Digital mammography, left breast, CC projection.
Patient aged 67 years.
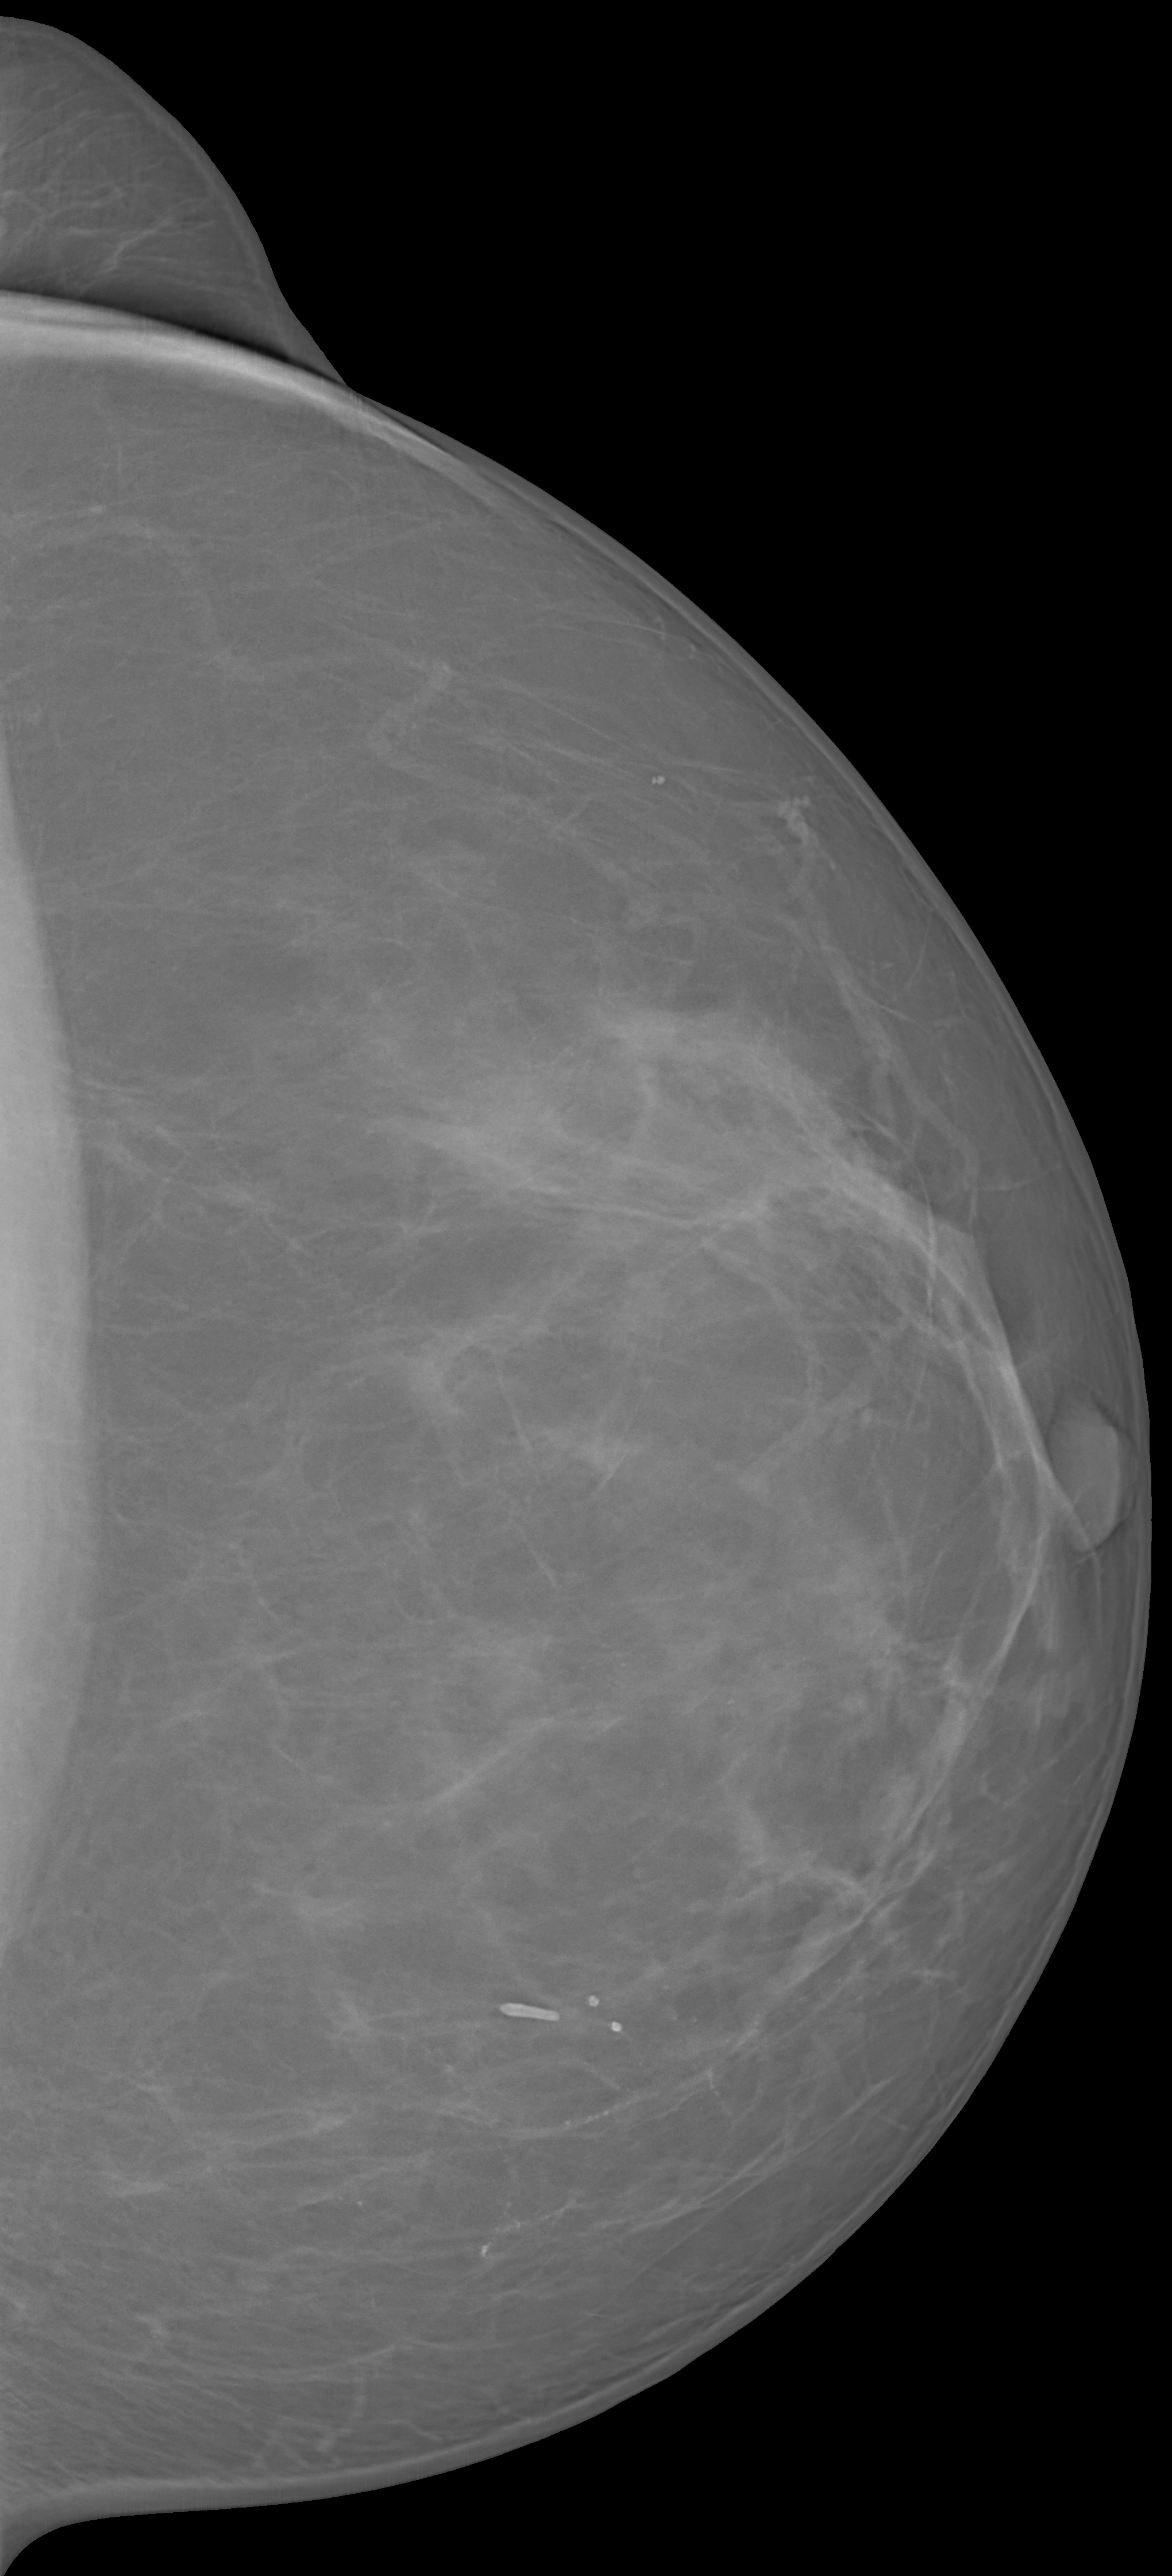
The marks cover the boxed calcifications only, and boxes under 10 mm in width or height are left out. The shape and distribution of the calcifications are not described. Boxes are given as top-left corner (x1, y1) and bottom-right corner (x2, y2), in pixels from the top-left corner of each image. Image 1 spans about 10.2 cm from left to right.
Marked in image 1: calcifications, at {"x1": 146, "y1": 1928, "x2": 929, "y2": 2300}.
Size of the box: about 68 x 32 mm (width x height).
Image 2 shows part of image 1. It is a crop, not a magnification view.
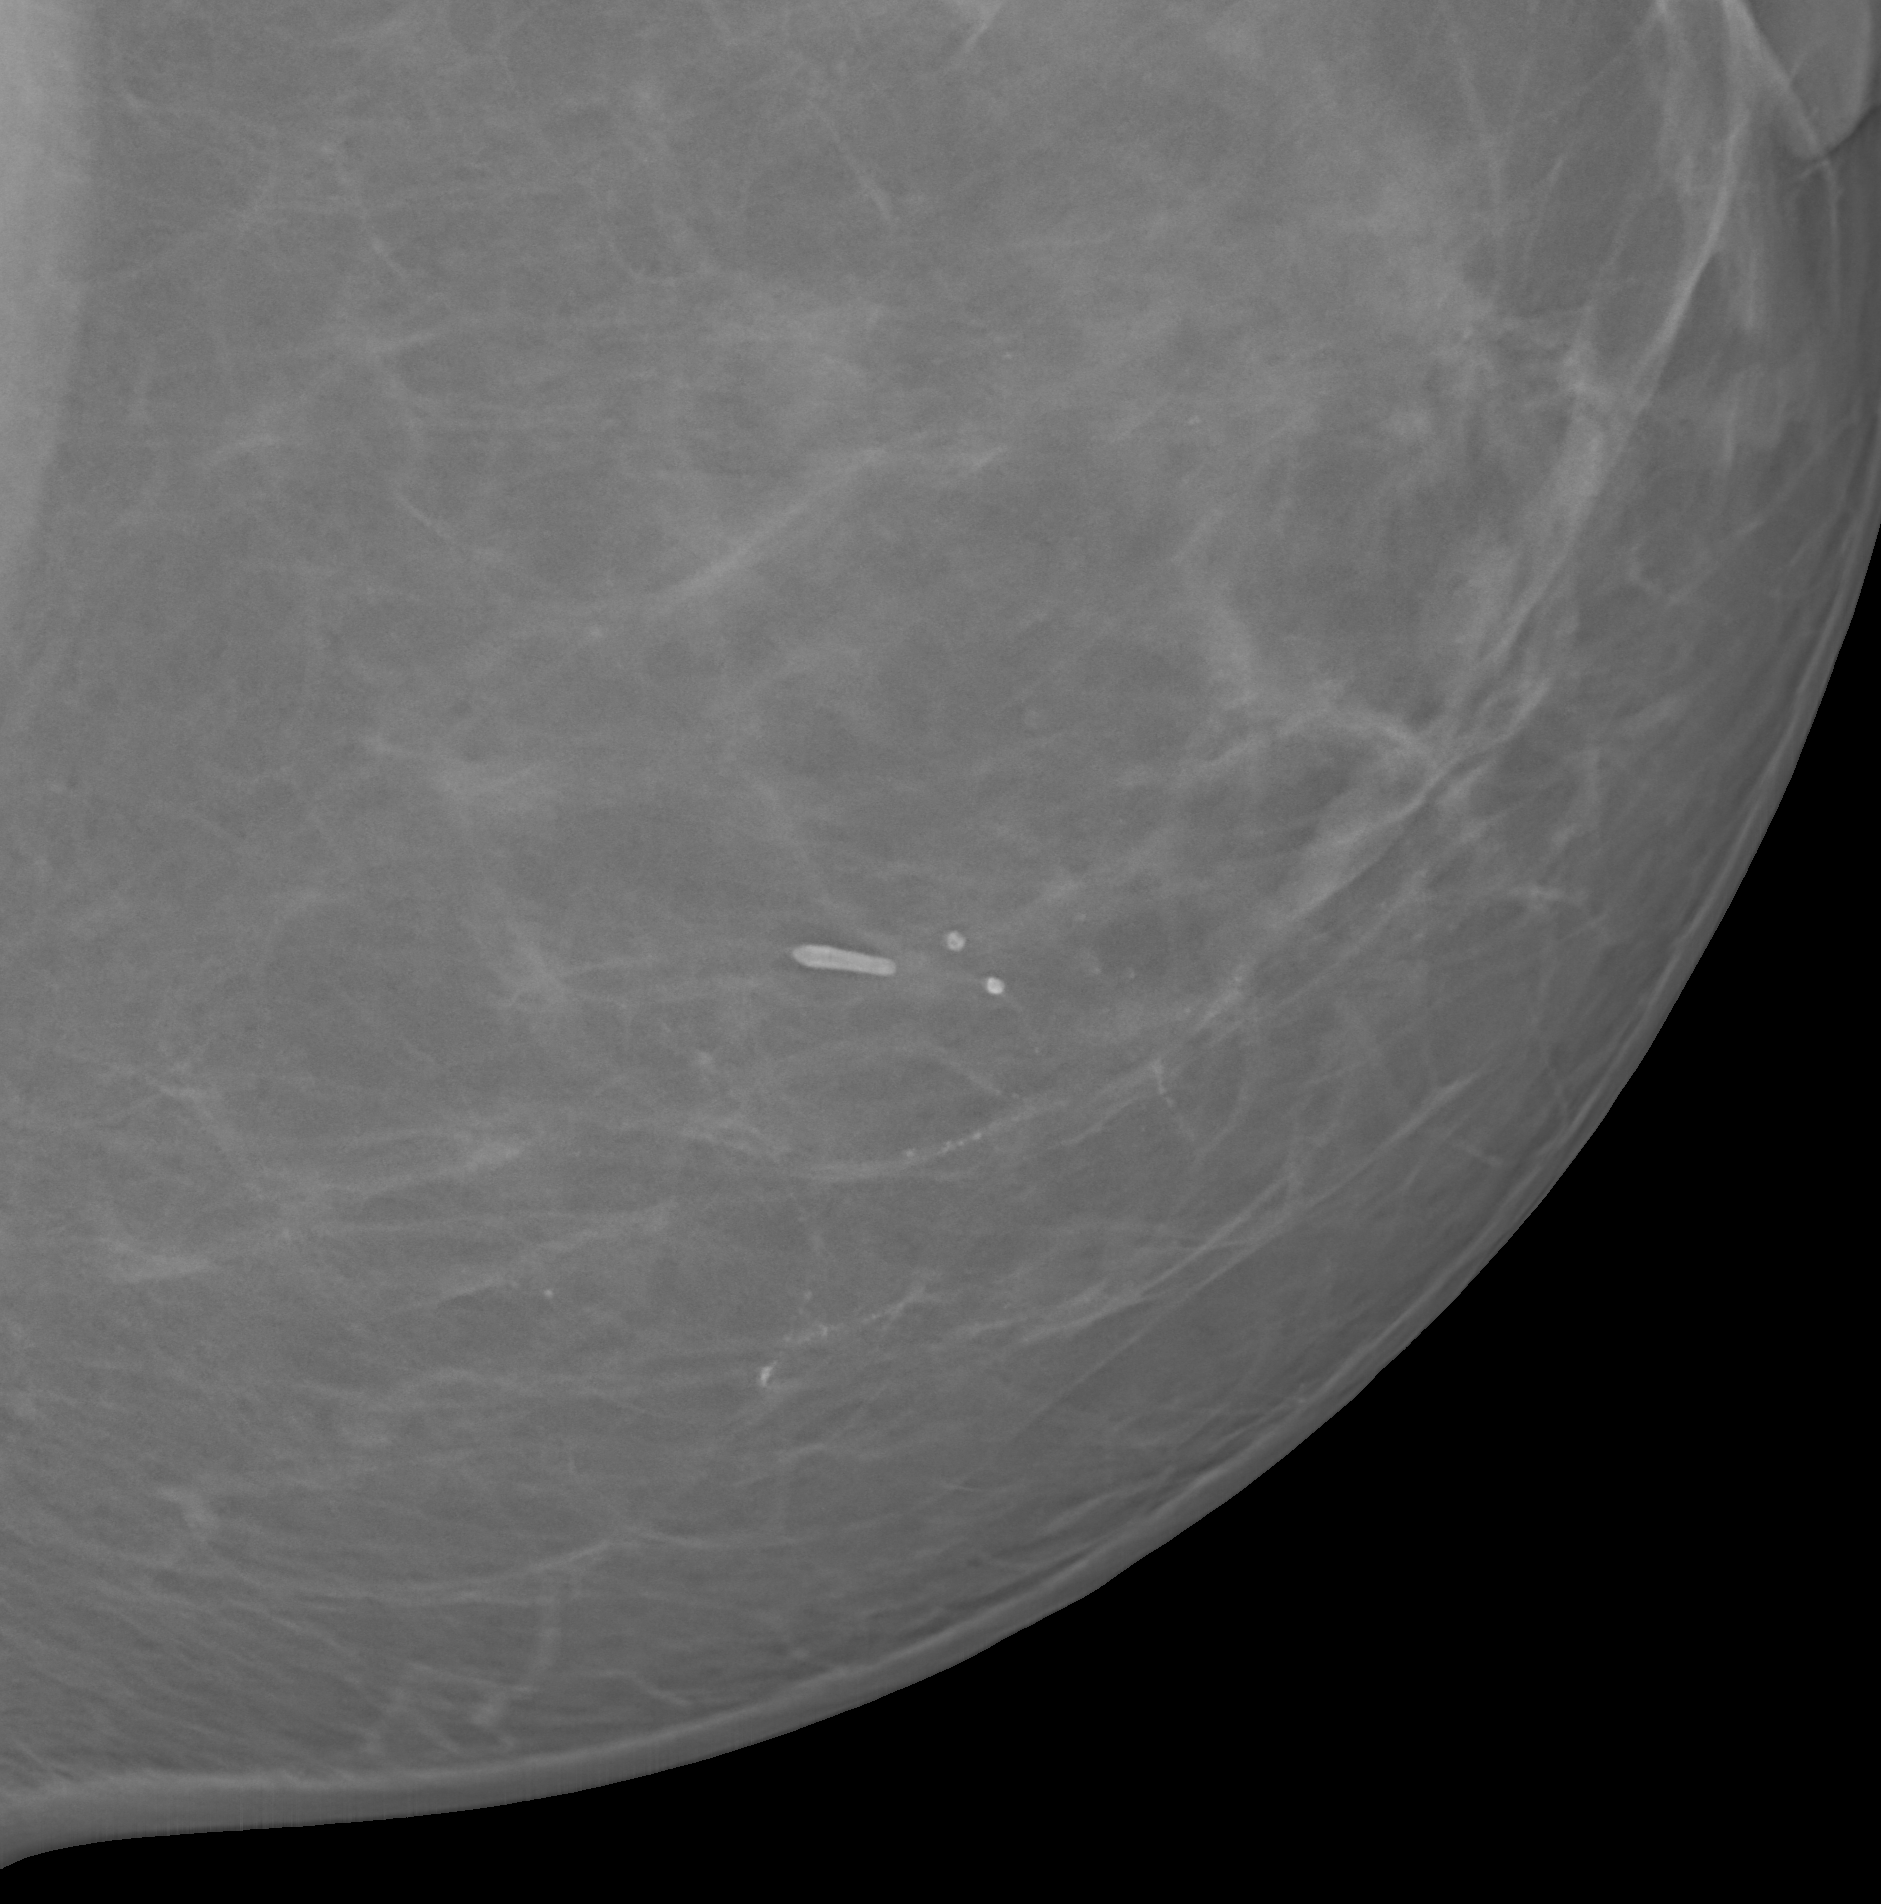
Calcifications are marked in image 2 (one box): {"x1": 177, "y1": 814, "x2": 1539, "y2": 1461}.